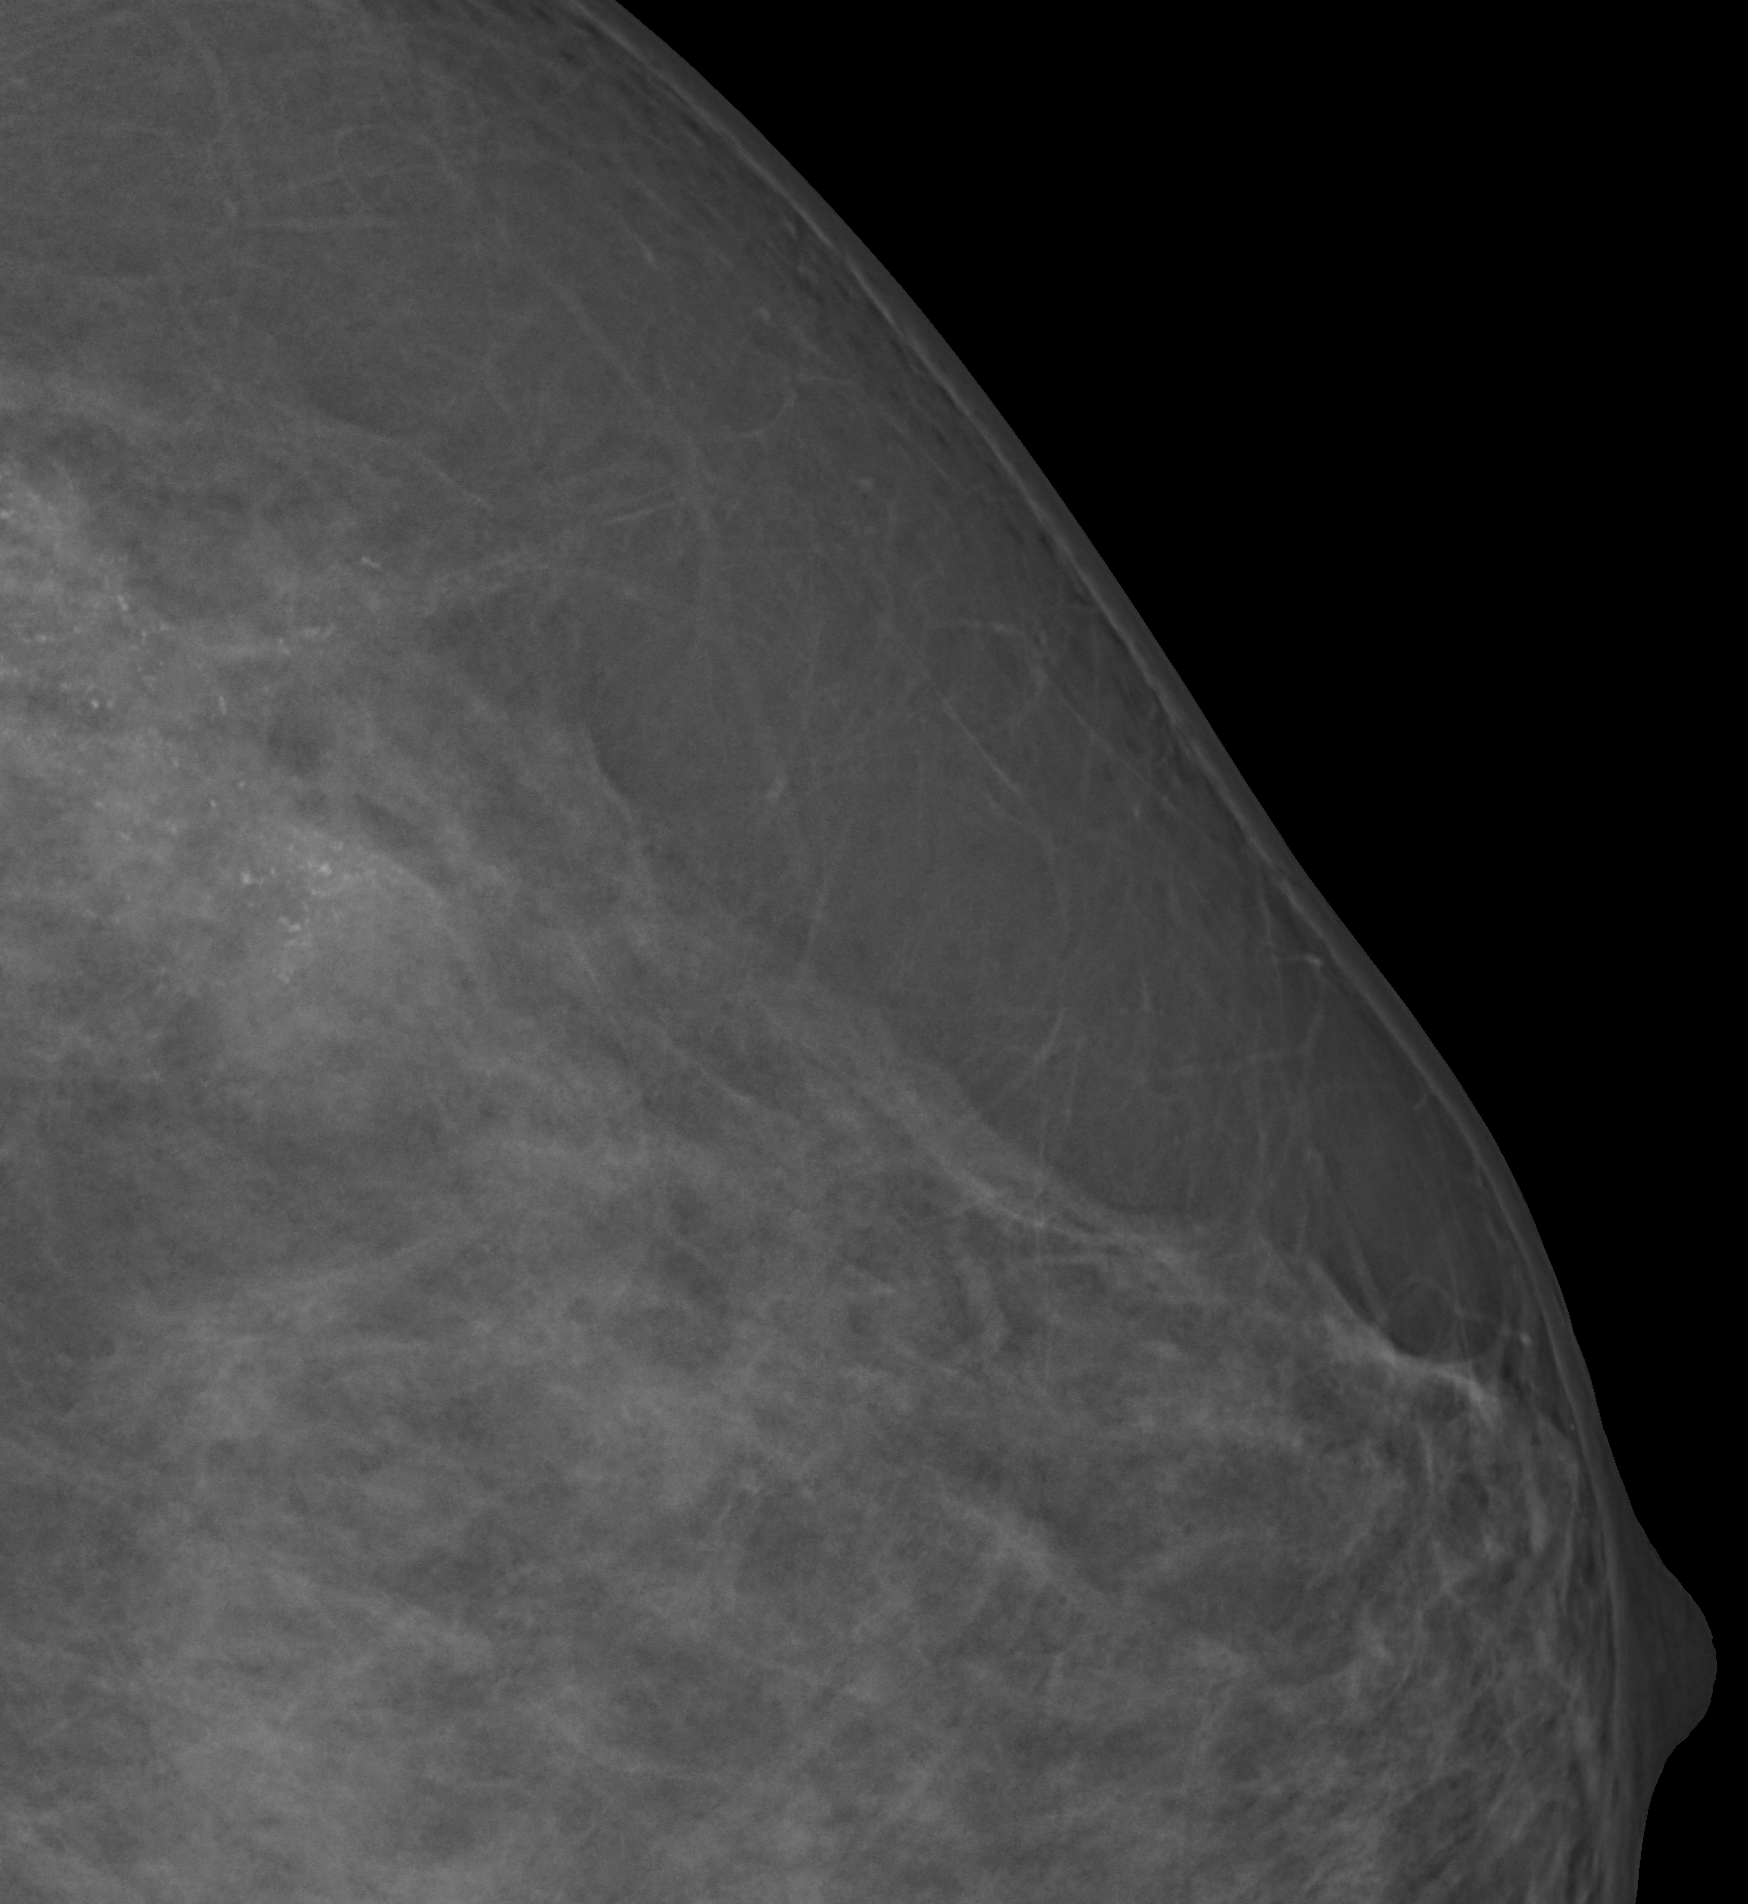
Cropped detail of a digital mammogram.
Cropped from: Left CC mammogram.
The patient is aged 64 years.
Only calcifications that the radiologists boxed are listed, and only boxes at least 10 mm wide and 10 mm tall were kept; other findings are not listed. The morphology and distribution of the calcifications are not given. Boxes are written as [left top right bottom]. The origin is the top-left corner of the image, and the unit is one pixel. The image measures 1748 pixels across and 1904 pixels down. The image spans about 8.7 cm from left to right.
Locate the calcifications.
The radiologists marked calcifications: [22 405 358 1063].
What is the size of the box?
The box measures about 17 x 33 mm (width x height).